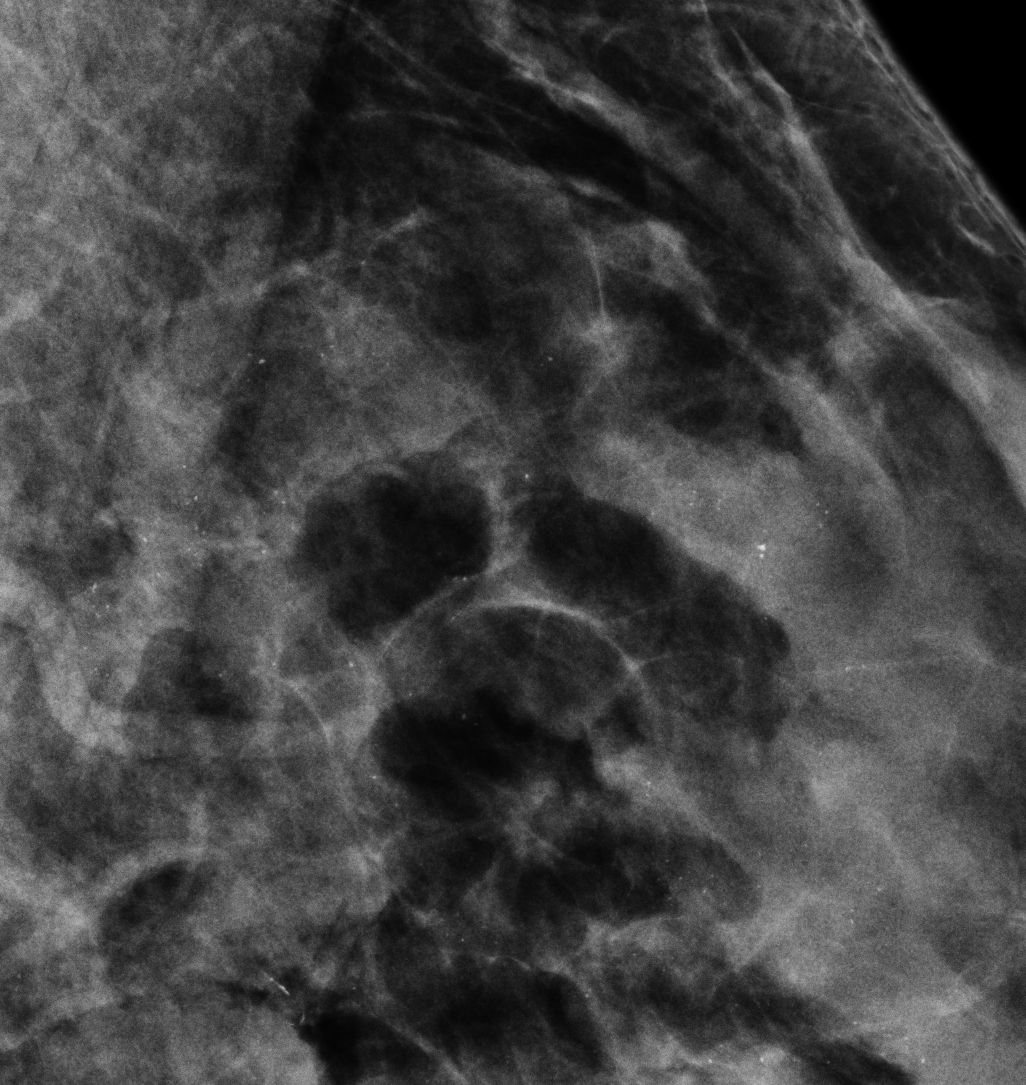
Close-up crop from a mammogram.
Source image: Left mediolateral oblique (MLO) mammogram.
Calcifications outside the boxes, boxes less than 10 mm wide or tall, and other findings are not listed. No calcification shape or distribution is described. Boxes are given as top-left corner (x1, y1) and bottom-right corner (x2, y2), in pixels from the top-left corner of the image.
Marked calcifications: (x1=37, y1=328, x2=347, y2=745)